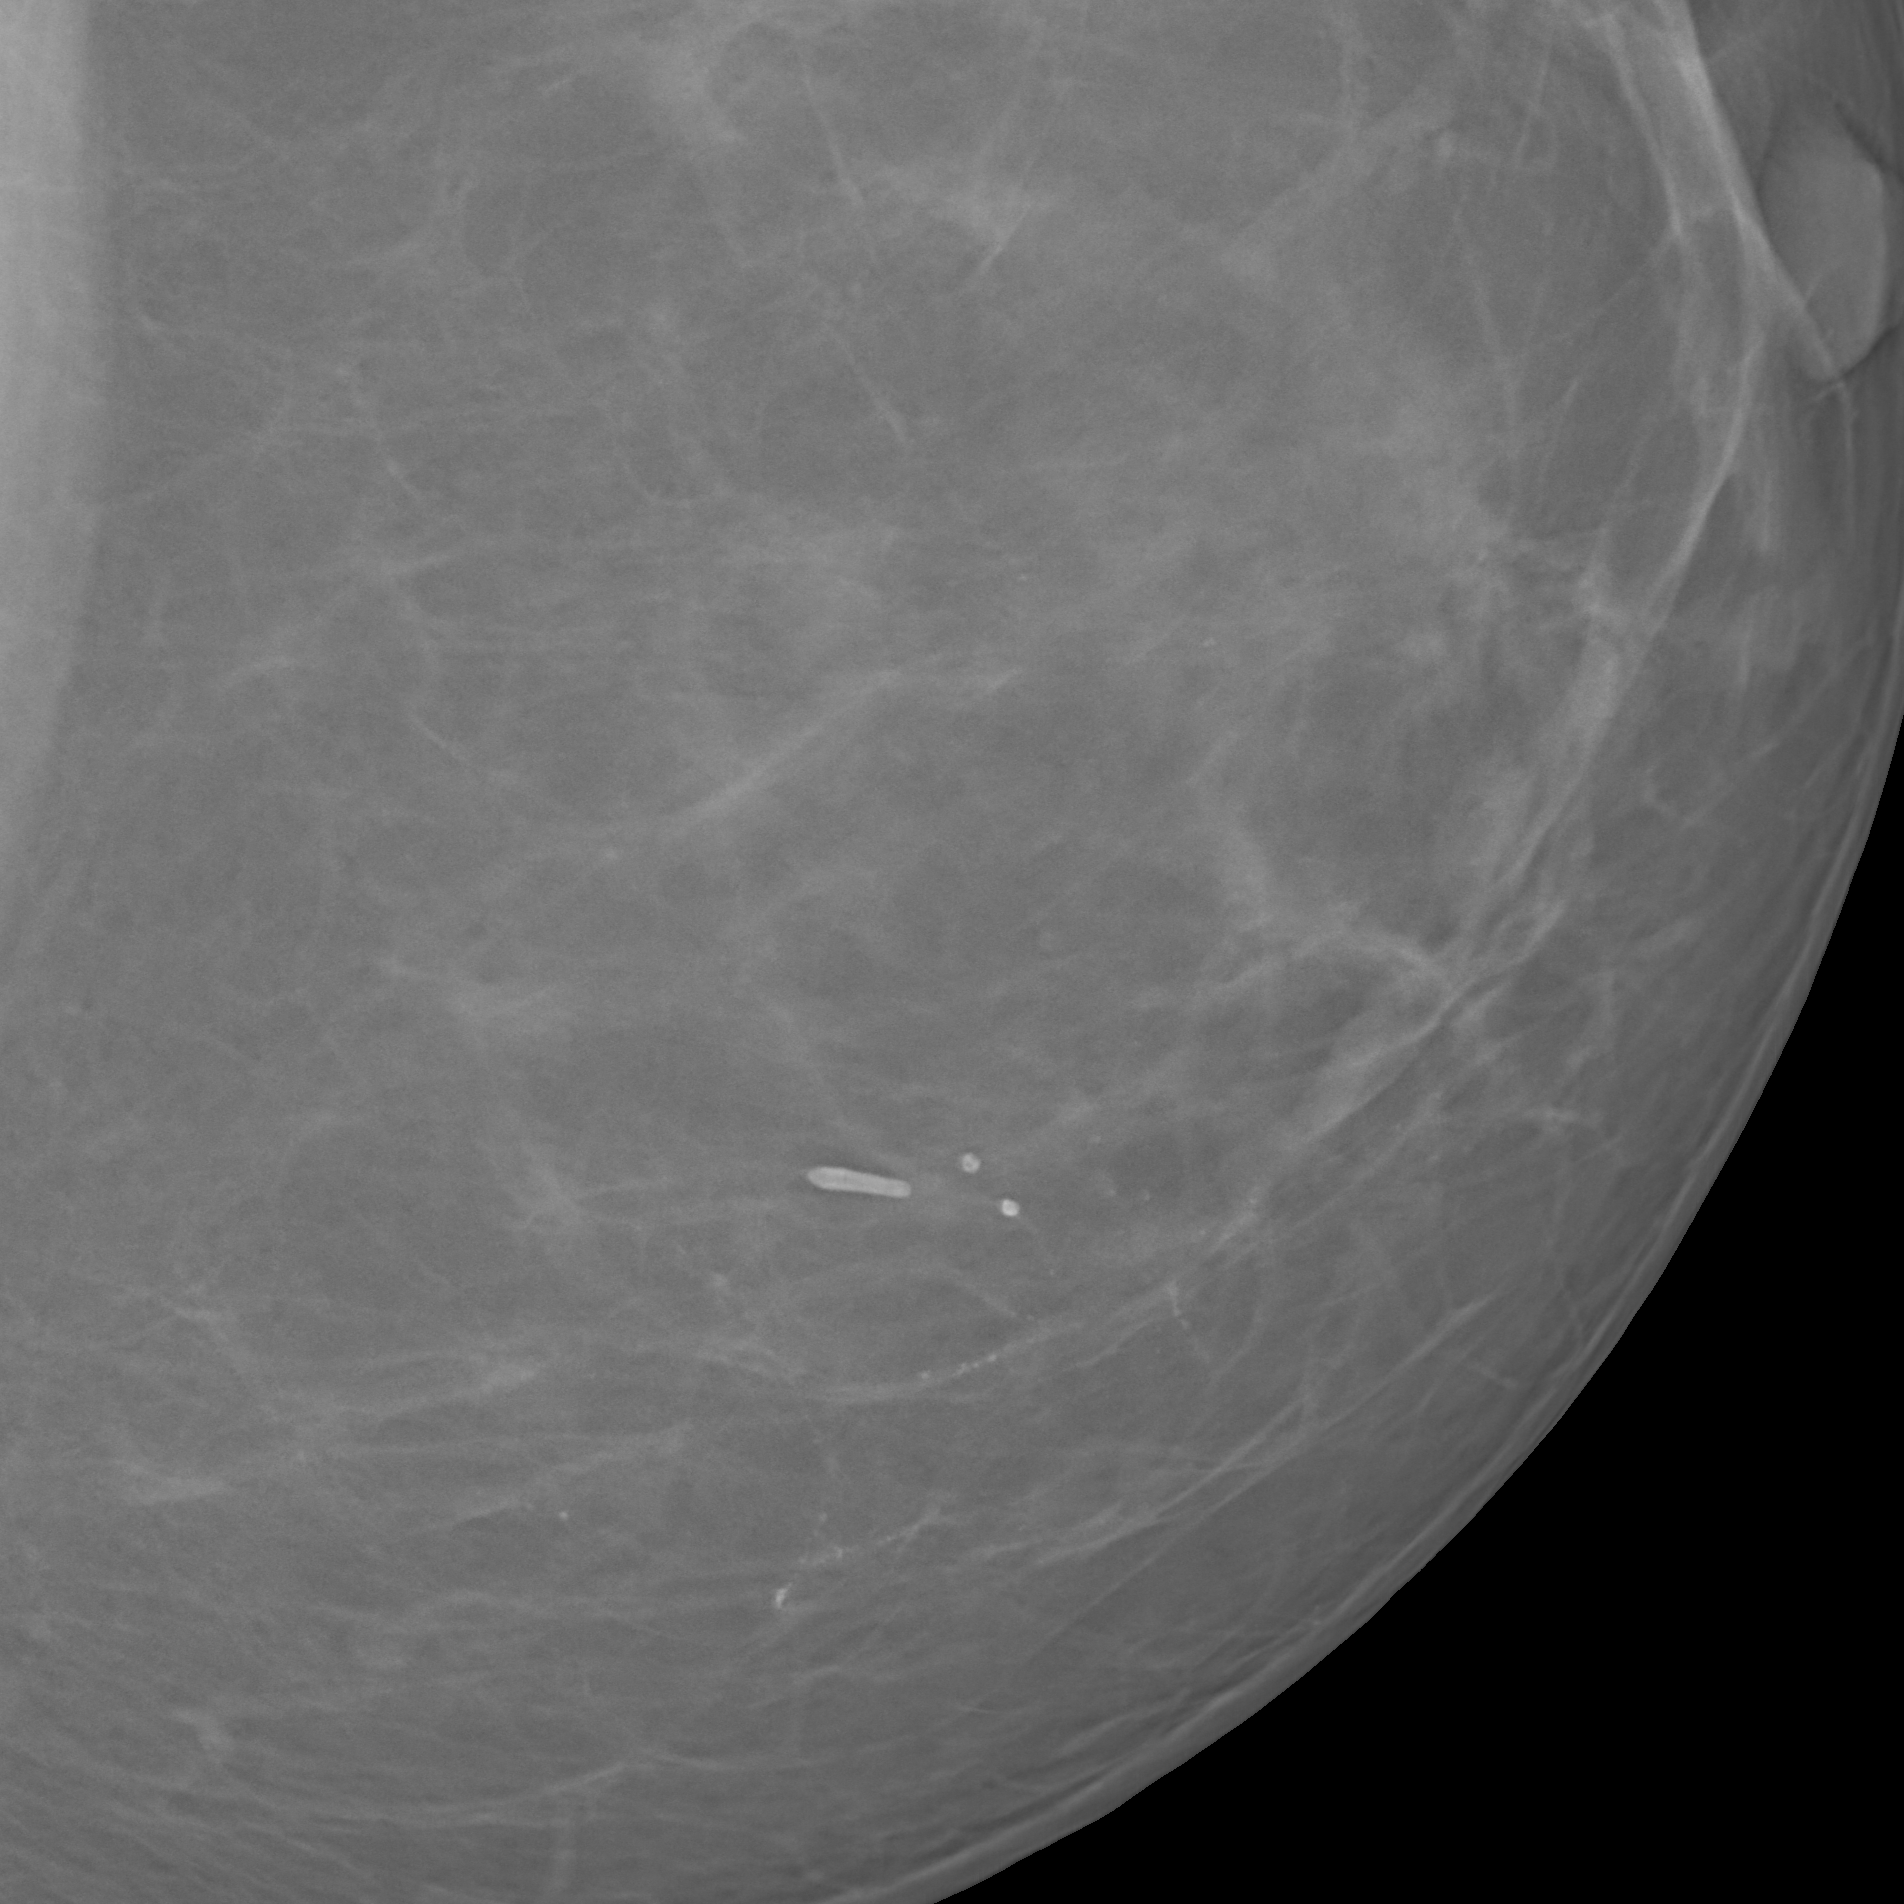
Cropped detail of a digital mammogram.
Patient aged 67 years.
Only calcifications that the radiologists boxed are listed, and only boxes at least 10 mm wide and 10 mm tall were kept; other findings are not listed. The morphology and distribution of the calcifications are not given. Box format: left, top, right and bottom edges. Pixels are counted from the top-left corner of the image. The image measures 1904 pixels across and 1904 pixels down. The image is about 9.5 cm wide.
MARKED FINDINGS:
Marked: calcifications, at {"left": 192, "top": 1036, "right": 1554, "bottom": 1683}.
The box measures about 68 x 32 mm (width x height).